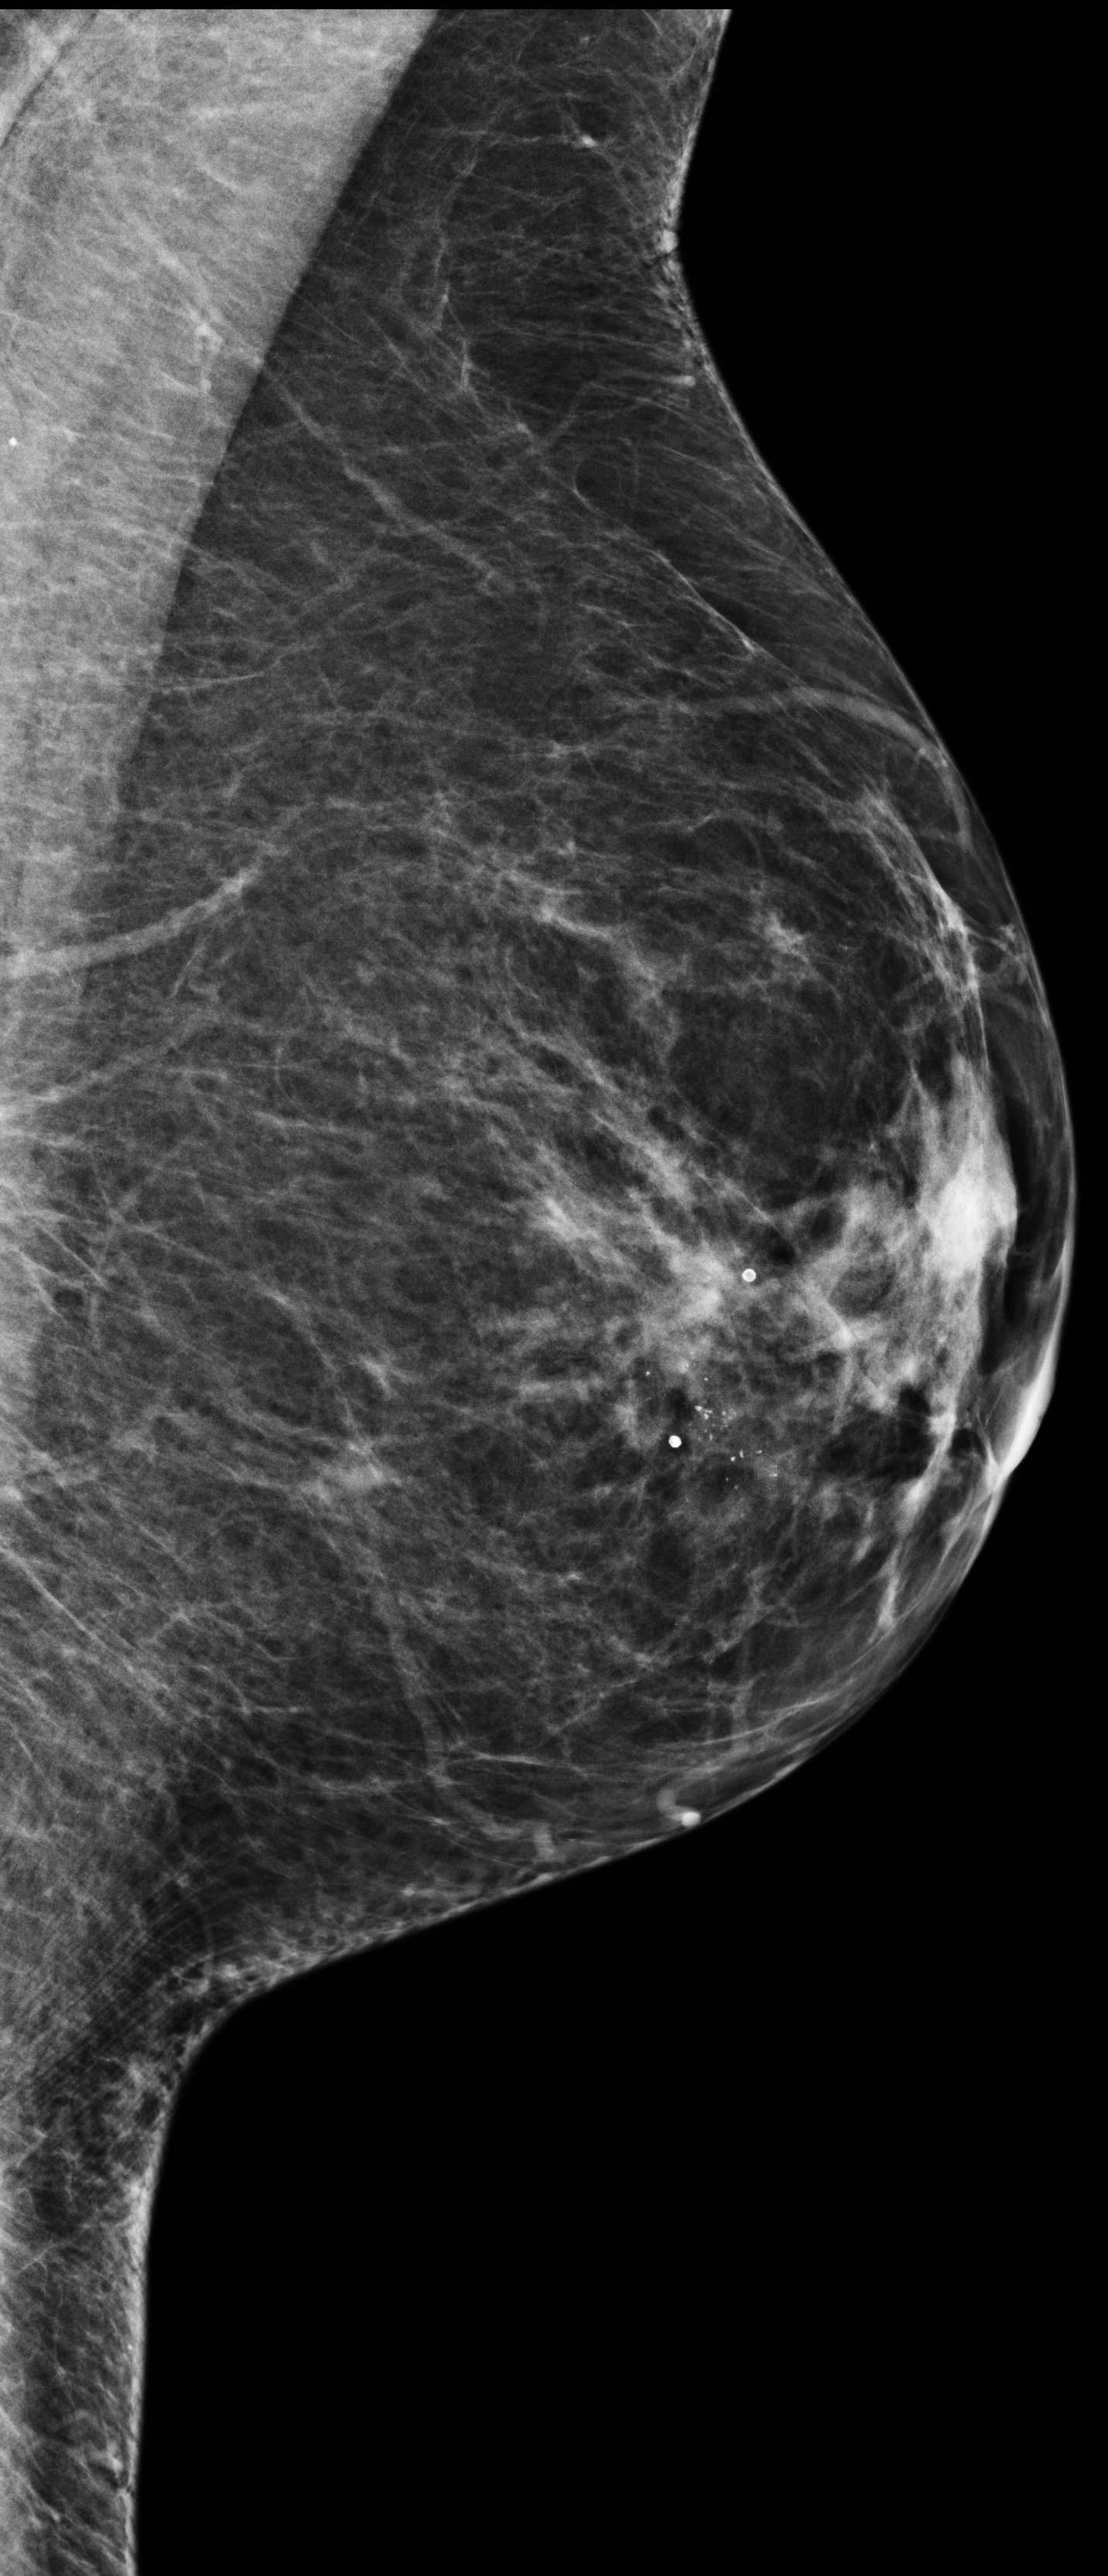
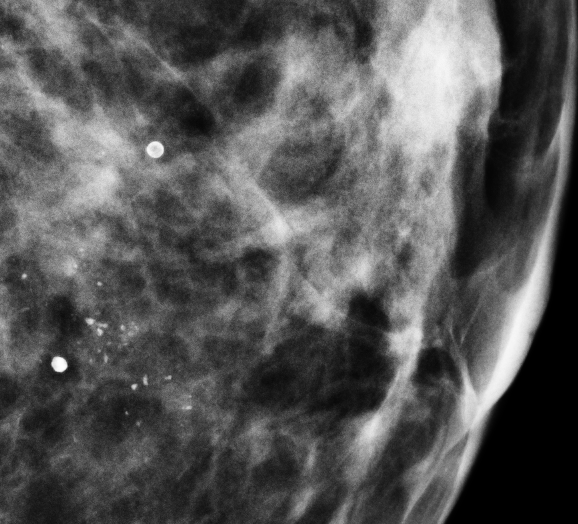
Examination: mammography. Left breast, mediolateral oblique (MLO) view.
Acquired on a Hologic unit.
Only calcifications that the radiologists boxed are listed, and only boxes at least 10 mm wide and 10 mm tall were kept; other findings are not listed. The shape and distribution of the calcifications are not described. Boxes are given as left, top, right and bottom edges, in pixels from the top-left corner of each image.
Marked microcalcifications in image 1: {"left": 658, "top": 1303, "right": 820, "bottom": 1516}
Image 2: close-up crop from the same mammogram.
Marked microcalcifications in image 2: {"left": 37, "top": 186, "right": 247, "bottom": 460}